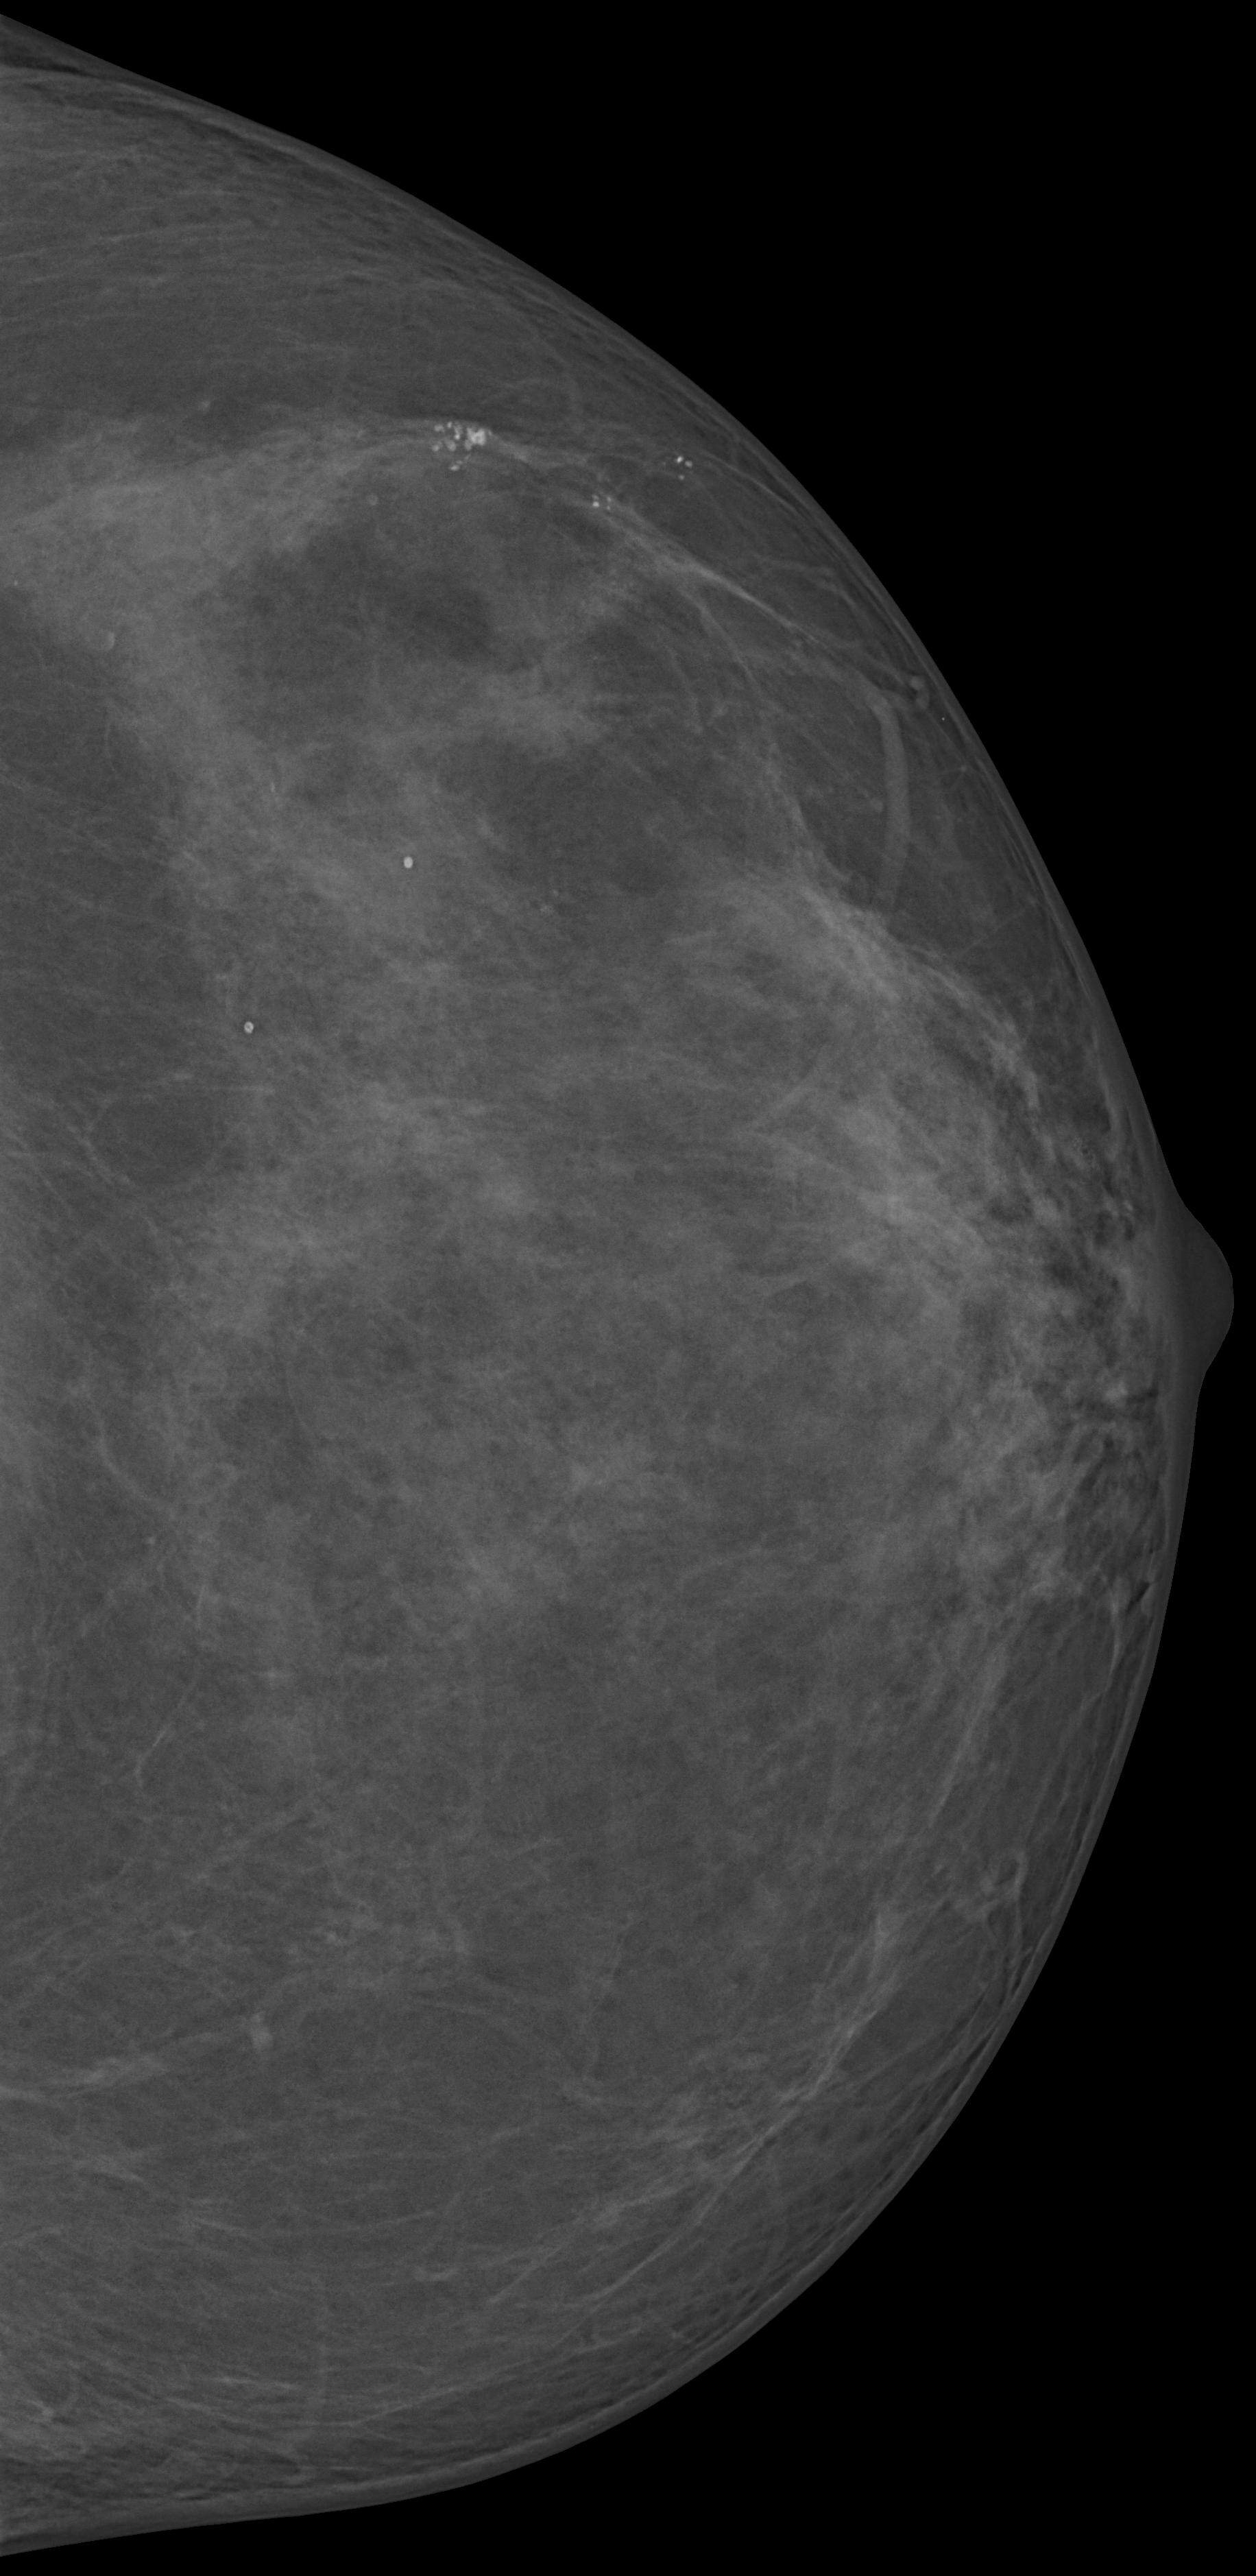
Examination: mammography. Left breast, craniocaudal view.
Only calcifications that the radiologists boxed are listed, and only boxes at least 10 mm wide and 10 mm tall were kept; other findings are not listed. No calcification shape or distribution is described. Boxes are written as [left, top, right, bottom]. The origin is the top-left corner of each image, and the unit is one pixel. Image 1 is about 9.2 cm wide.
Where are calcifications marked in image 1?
Calcifications are marked in image 1 (one box): [362, 410, 662, 551].
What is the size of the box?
The box measures about 22 x 10 mm (width x height).
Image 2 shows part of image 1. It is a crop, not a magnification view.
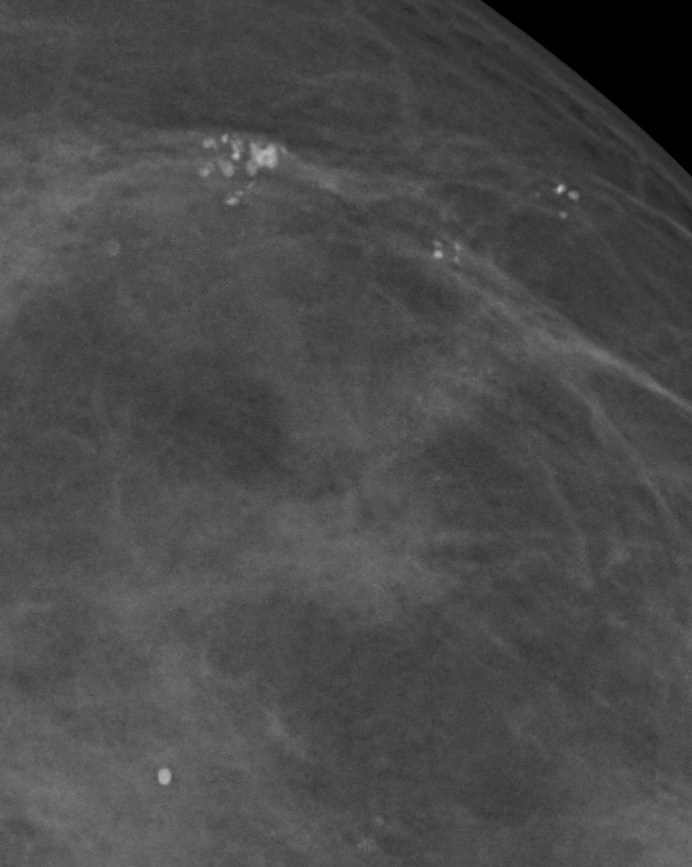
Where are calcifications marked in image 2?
The radiologists marked calcifications in image 2: [97, 117, 534, 323].